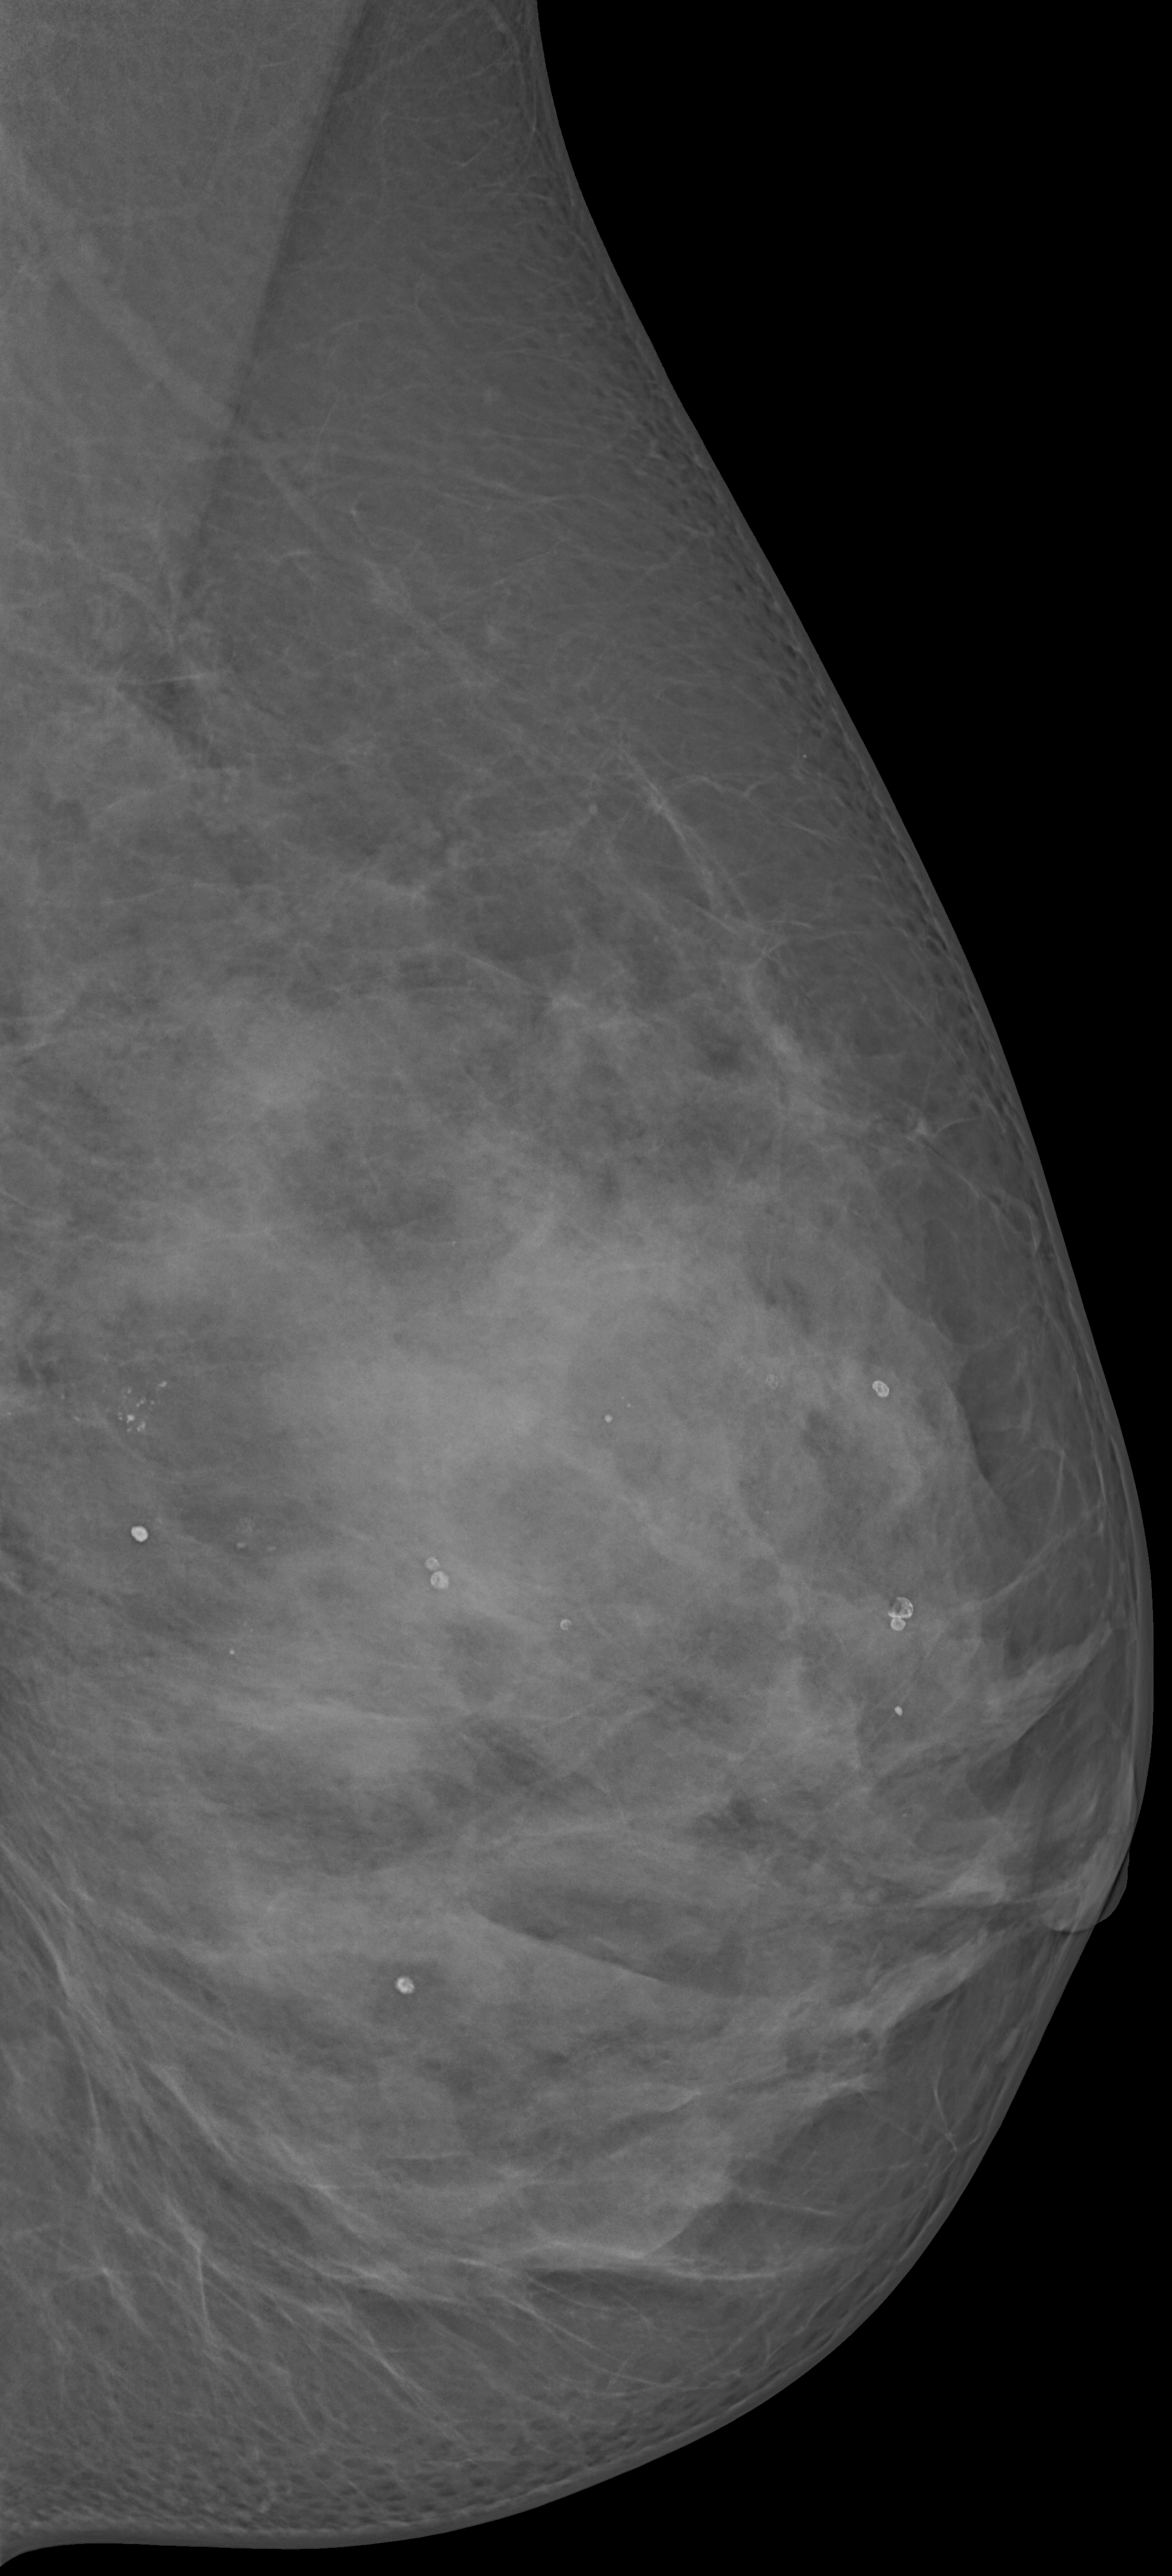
This is the mediolateral oblique (MLO) view of the left breast.
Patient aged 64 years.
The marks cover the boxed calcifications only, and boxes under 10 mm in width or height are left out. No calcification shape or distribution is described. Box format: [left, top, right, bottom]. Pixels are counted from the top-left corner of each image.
{"image": 1, "finding": "microcalcifications", "boxes": [[27, 1342, 178, 1466]]}
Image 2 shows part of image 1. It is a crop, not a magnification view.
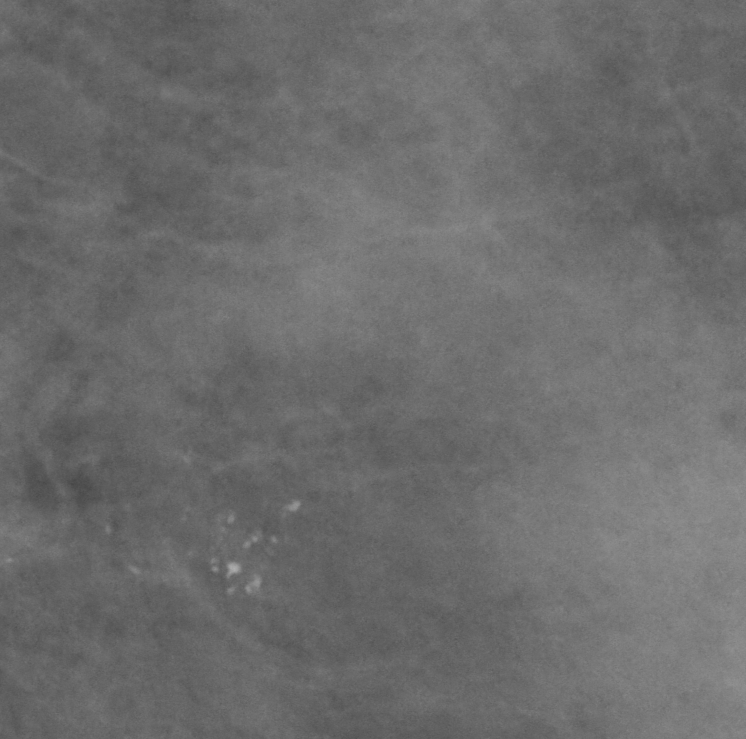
{"image": 2, "finding": "microcalcifications", "boxes": [[42, 428, 321, 658]]}